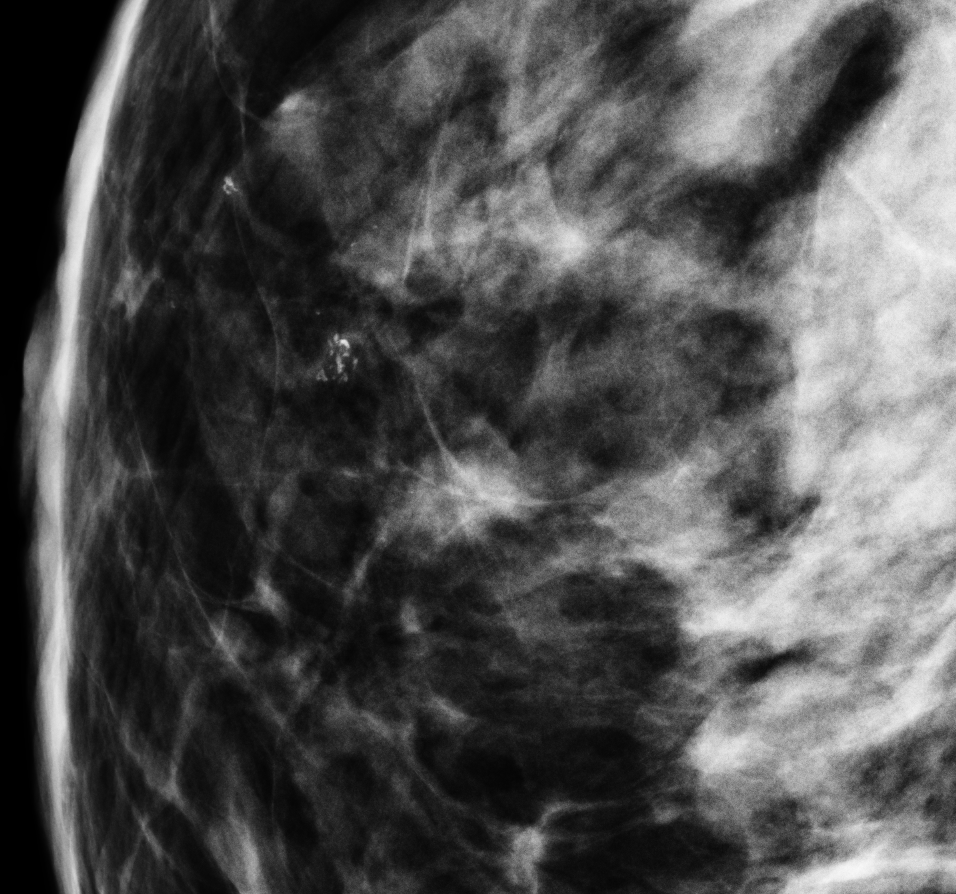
Close-up crop from a mammogram.
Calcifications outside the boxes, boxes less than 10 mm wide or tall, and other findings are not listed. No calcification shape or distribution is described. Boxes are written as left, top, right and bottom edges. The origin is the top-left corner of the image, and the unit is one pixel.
In the image, one box marks calcifications, at (left=253, top=266, right=411, bottom=418).